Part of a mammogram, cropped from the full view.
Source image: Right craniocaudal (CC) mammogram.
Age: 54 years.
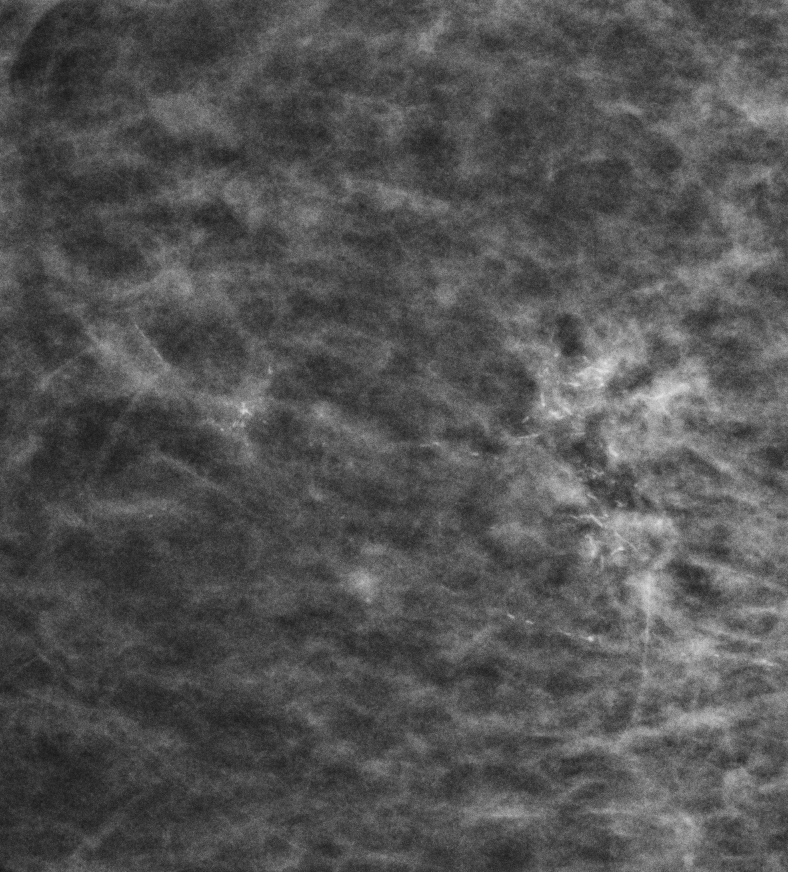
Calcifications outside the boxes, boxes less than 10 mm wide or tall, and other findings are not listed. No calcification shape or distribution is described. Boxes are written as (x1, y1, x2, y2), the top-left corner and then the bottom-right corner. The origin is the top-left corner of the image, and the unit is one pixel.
In the image, two boxes mark microcalcifications, at (173, 358, 359, 513) and (485, 333, 710, 688).